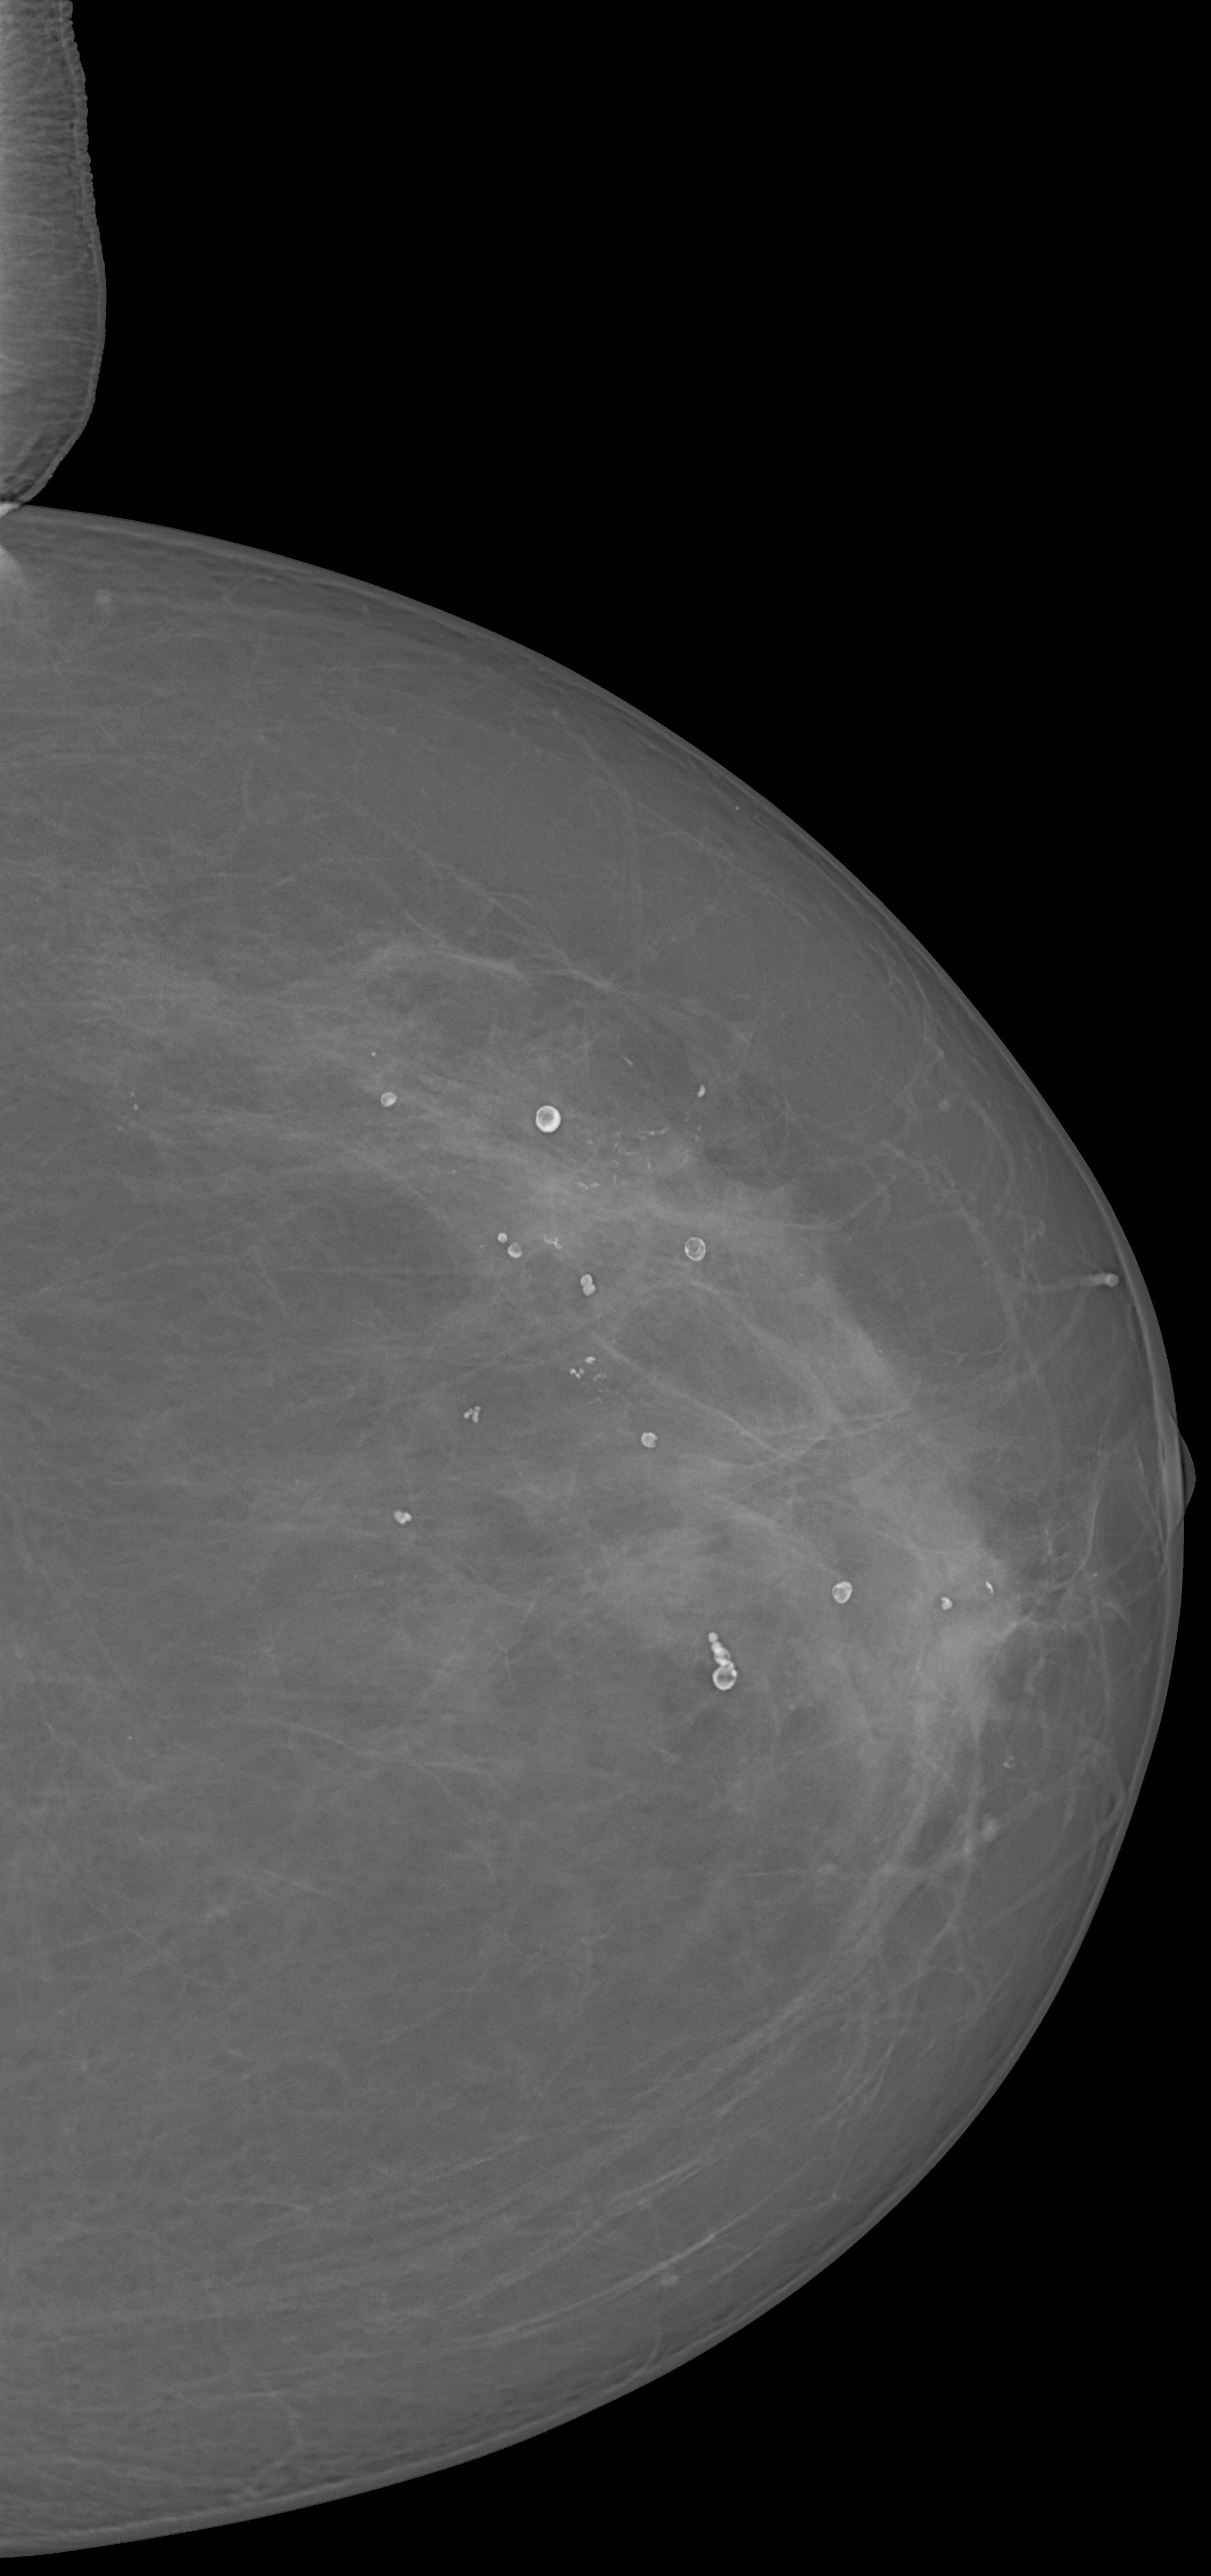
This is the CC view of the left breast.
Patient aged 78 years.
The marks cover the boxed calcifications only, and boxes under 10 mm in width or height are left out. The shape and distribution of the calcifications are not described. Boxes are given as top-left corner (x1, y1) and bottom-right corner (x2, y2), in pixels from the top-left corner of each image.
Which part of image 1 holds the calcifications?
Marked in image 1: calcifications, at (x1=524, y1=1111, x2=714, y2=1402).
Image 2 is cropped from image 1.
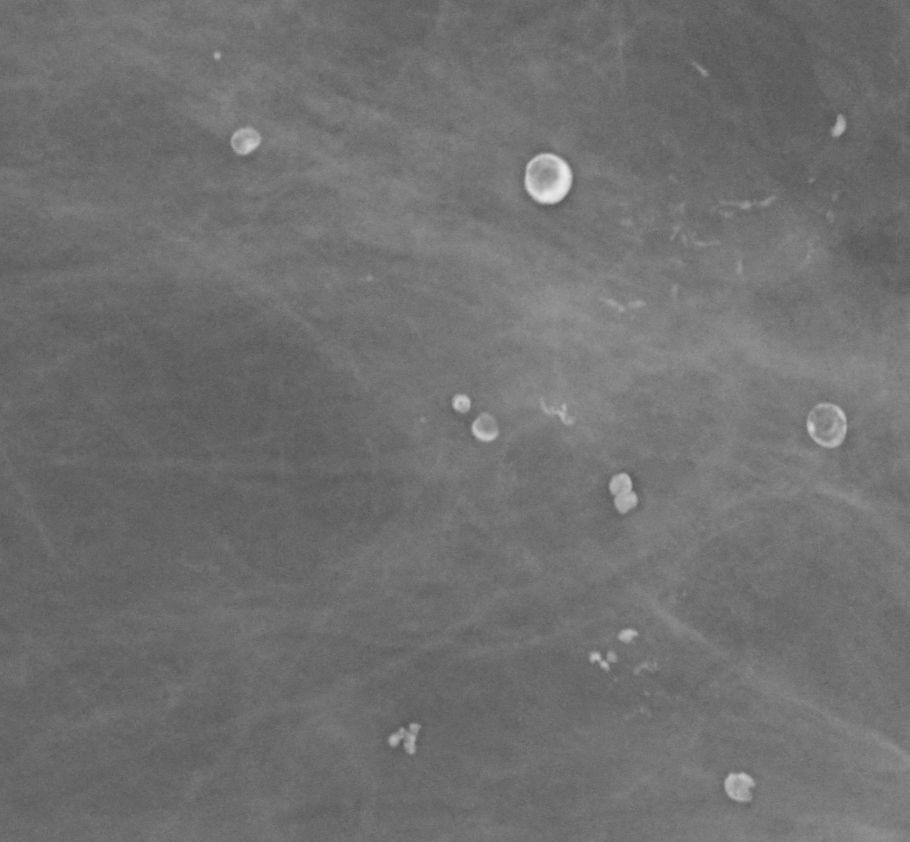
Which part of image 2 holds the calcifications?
In image 2, the box around the marked calcifications lies at (x1=503, y1=164, x2=863, y2=716).